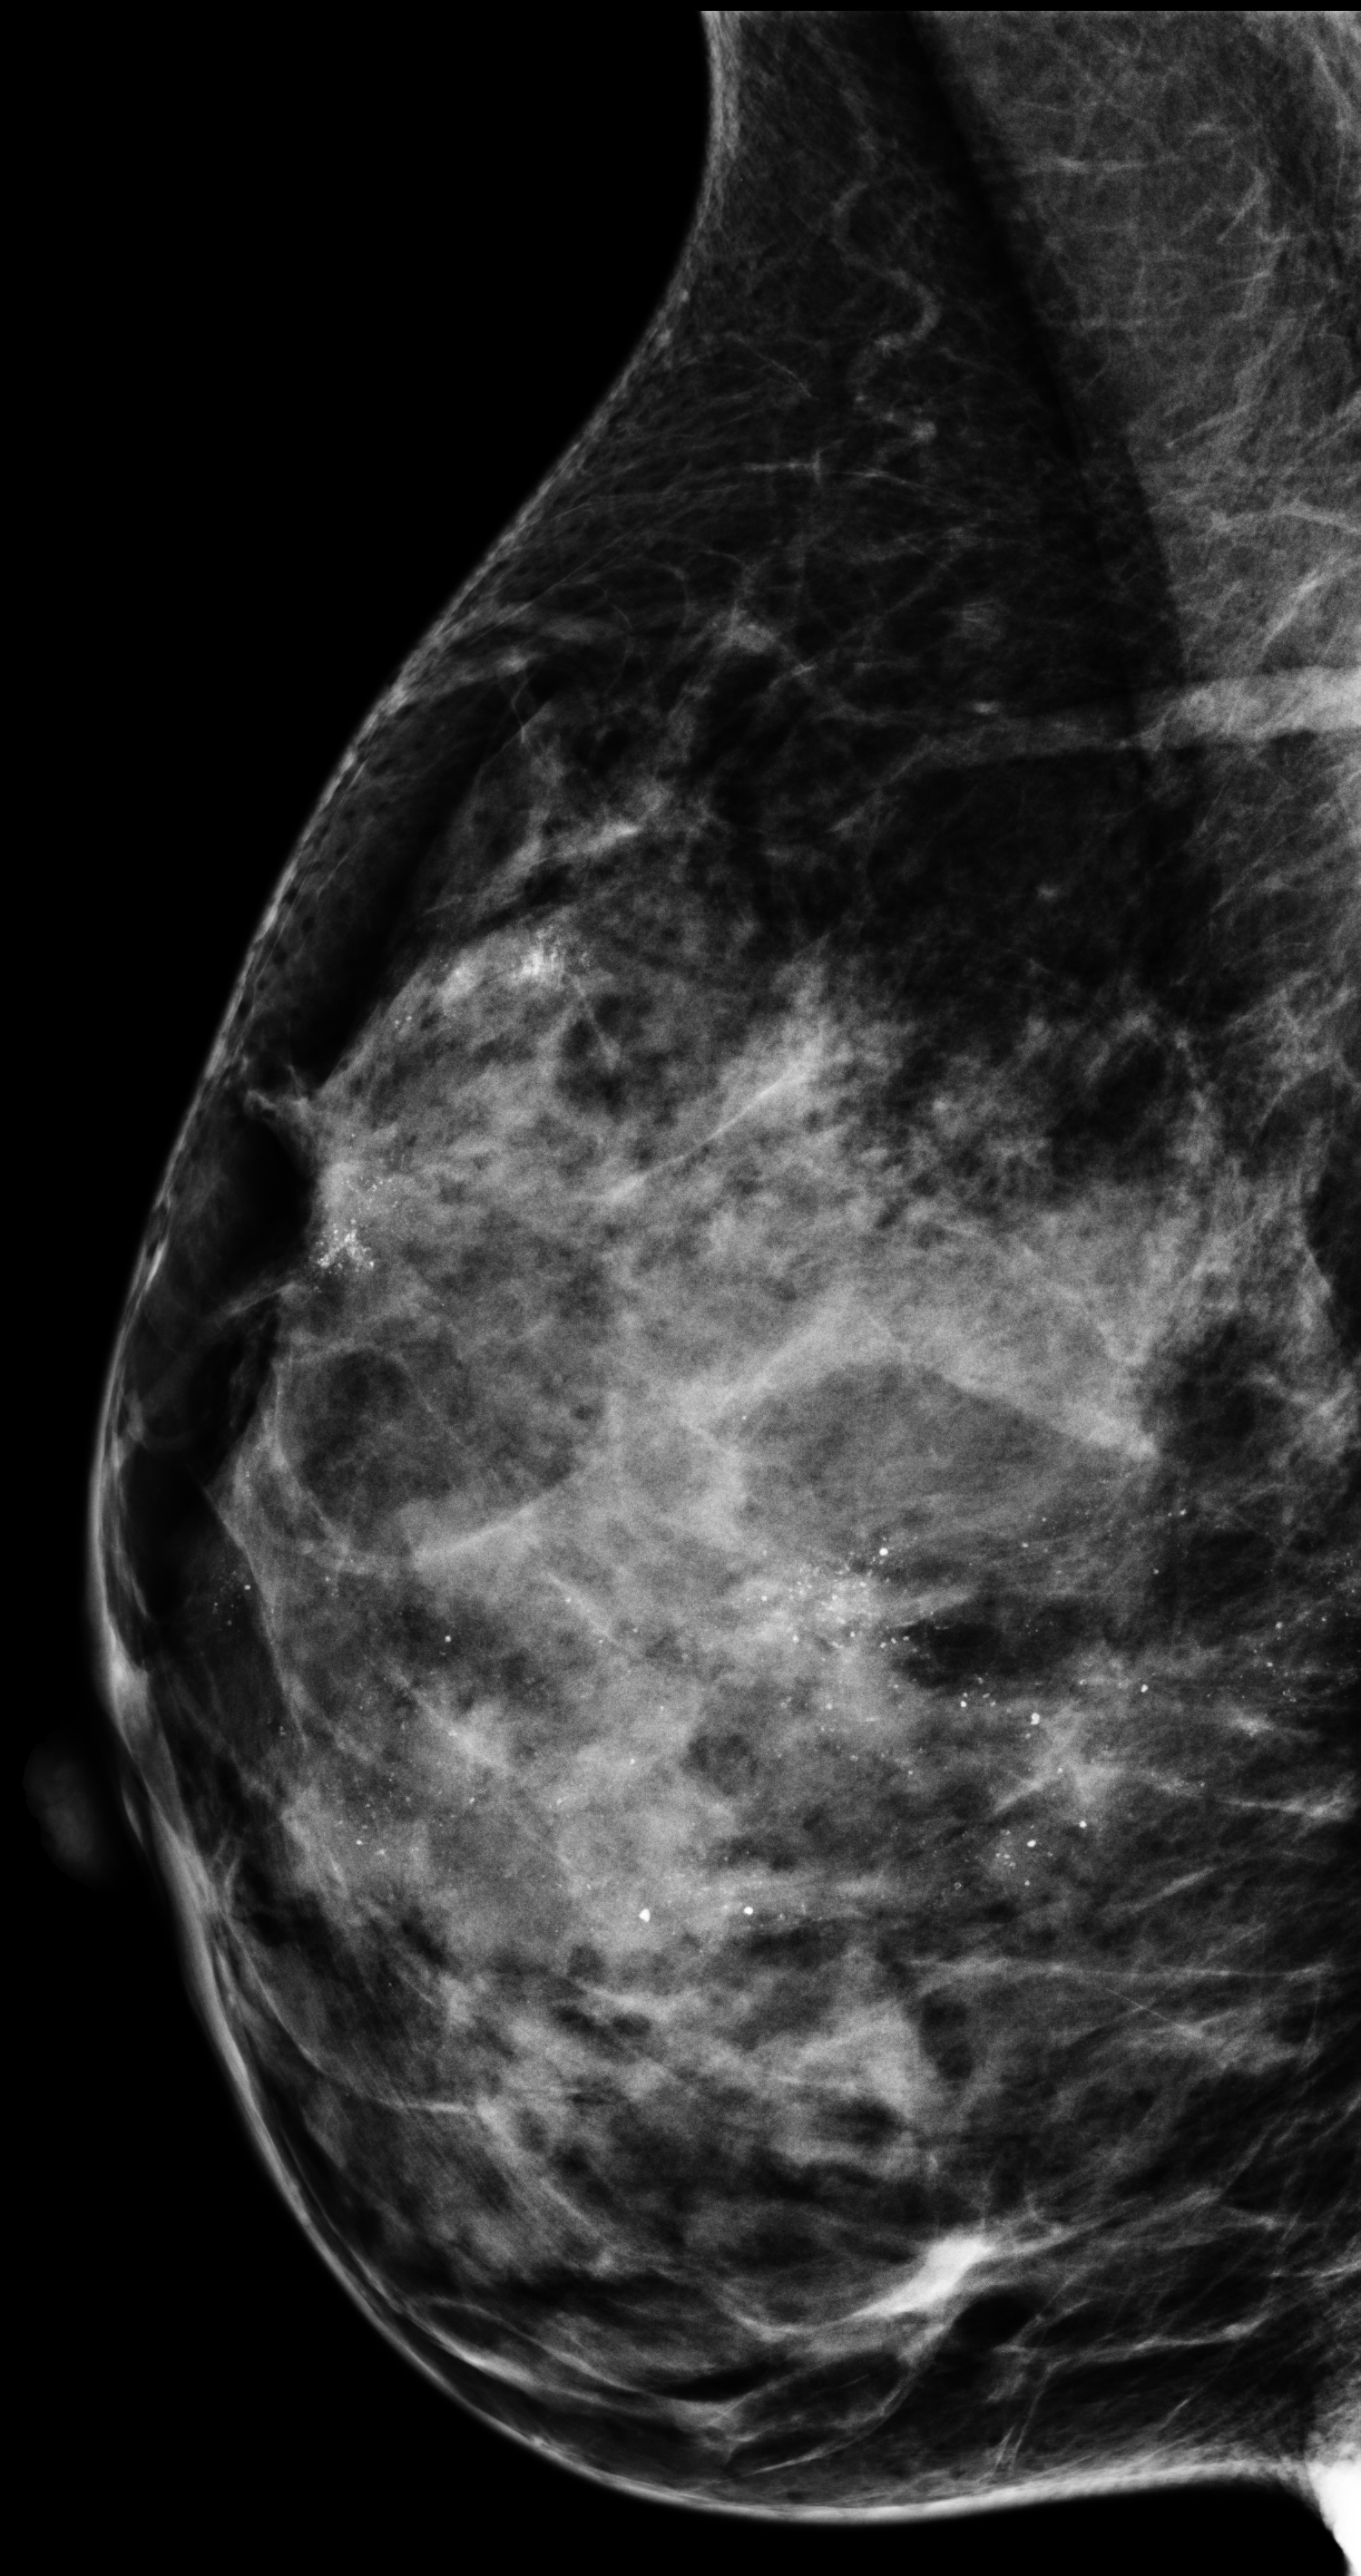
Examination: mammography. Right breast, MLO view.
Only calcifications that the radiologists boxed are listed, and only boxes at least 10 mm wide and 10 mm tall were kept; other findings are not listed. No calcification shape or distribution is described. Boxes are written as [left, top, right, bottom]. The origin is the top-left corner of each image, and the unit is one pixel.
Marked calcifications in image 1: [270, 1139, 431, 1283]; [345, 1740, 486, 1883]
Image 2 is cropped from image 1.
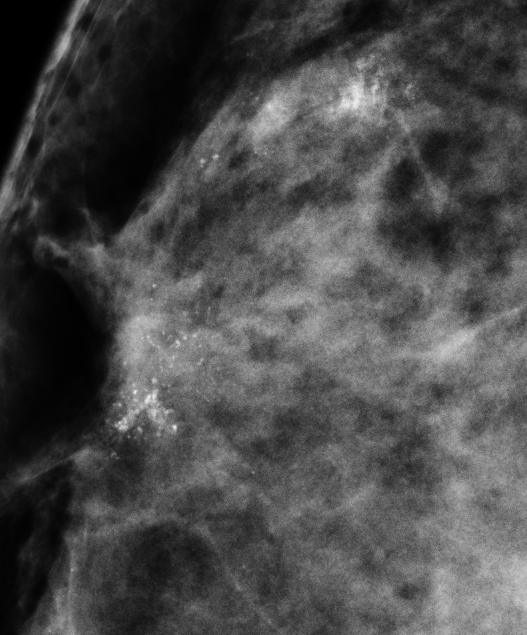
Marked calcifications in image 2: [63, 290, 240, 449]
Image 2 contains the first of the boxes listed for image 1.
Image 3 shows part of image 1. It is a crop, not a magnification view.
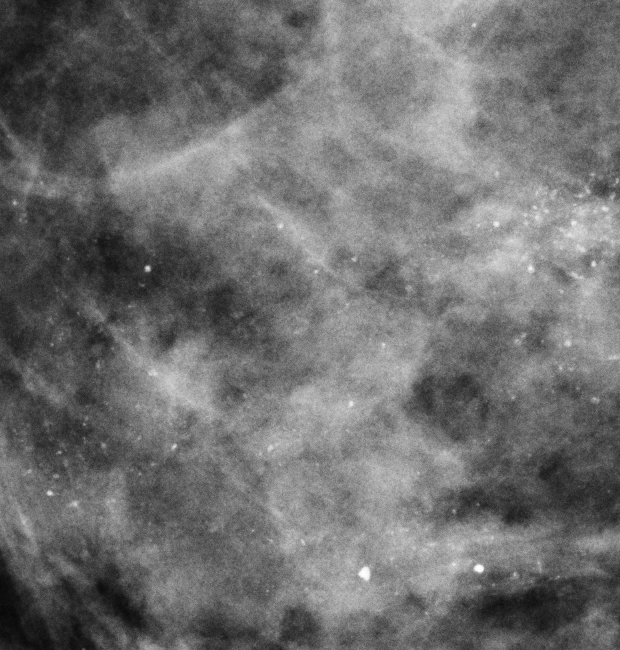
Marked calcifications in image 3: [34, 380, 190, 538]
Image 3 contains the second of the boxes listed for image 1.